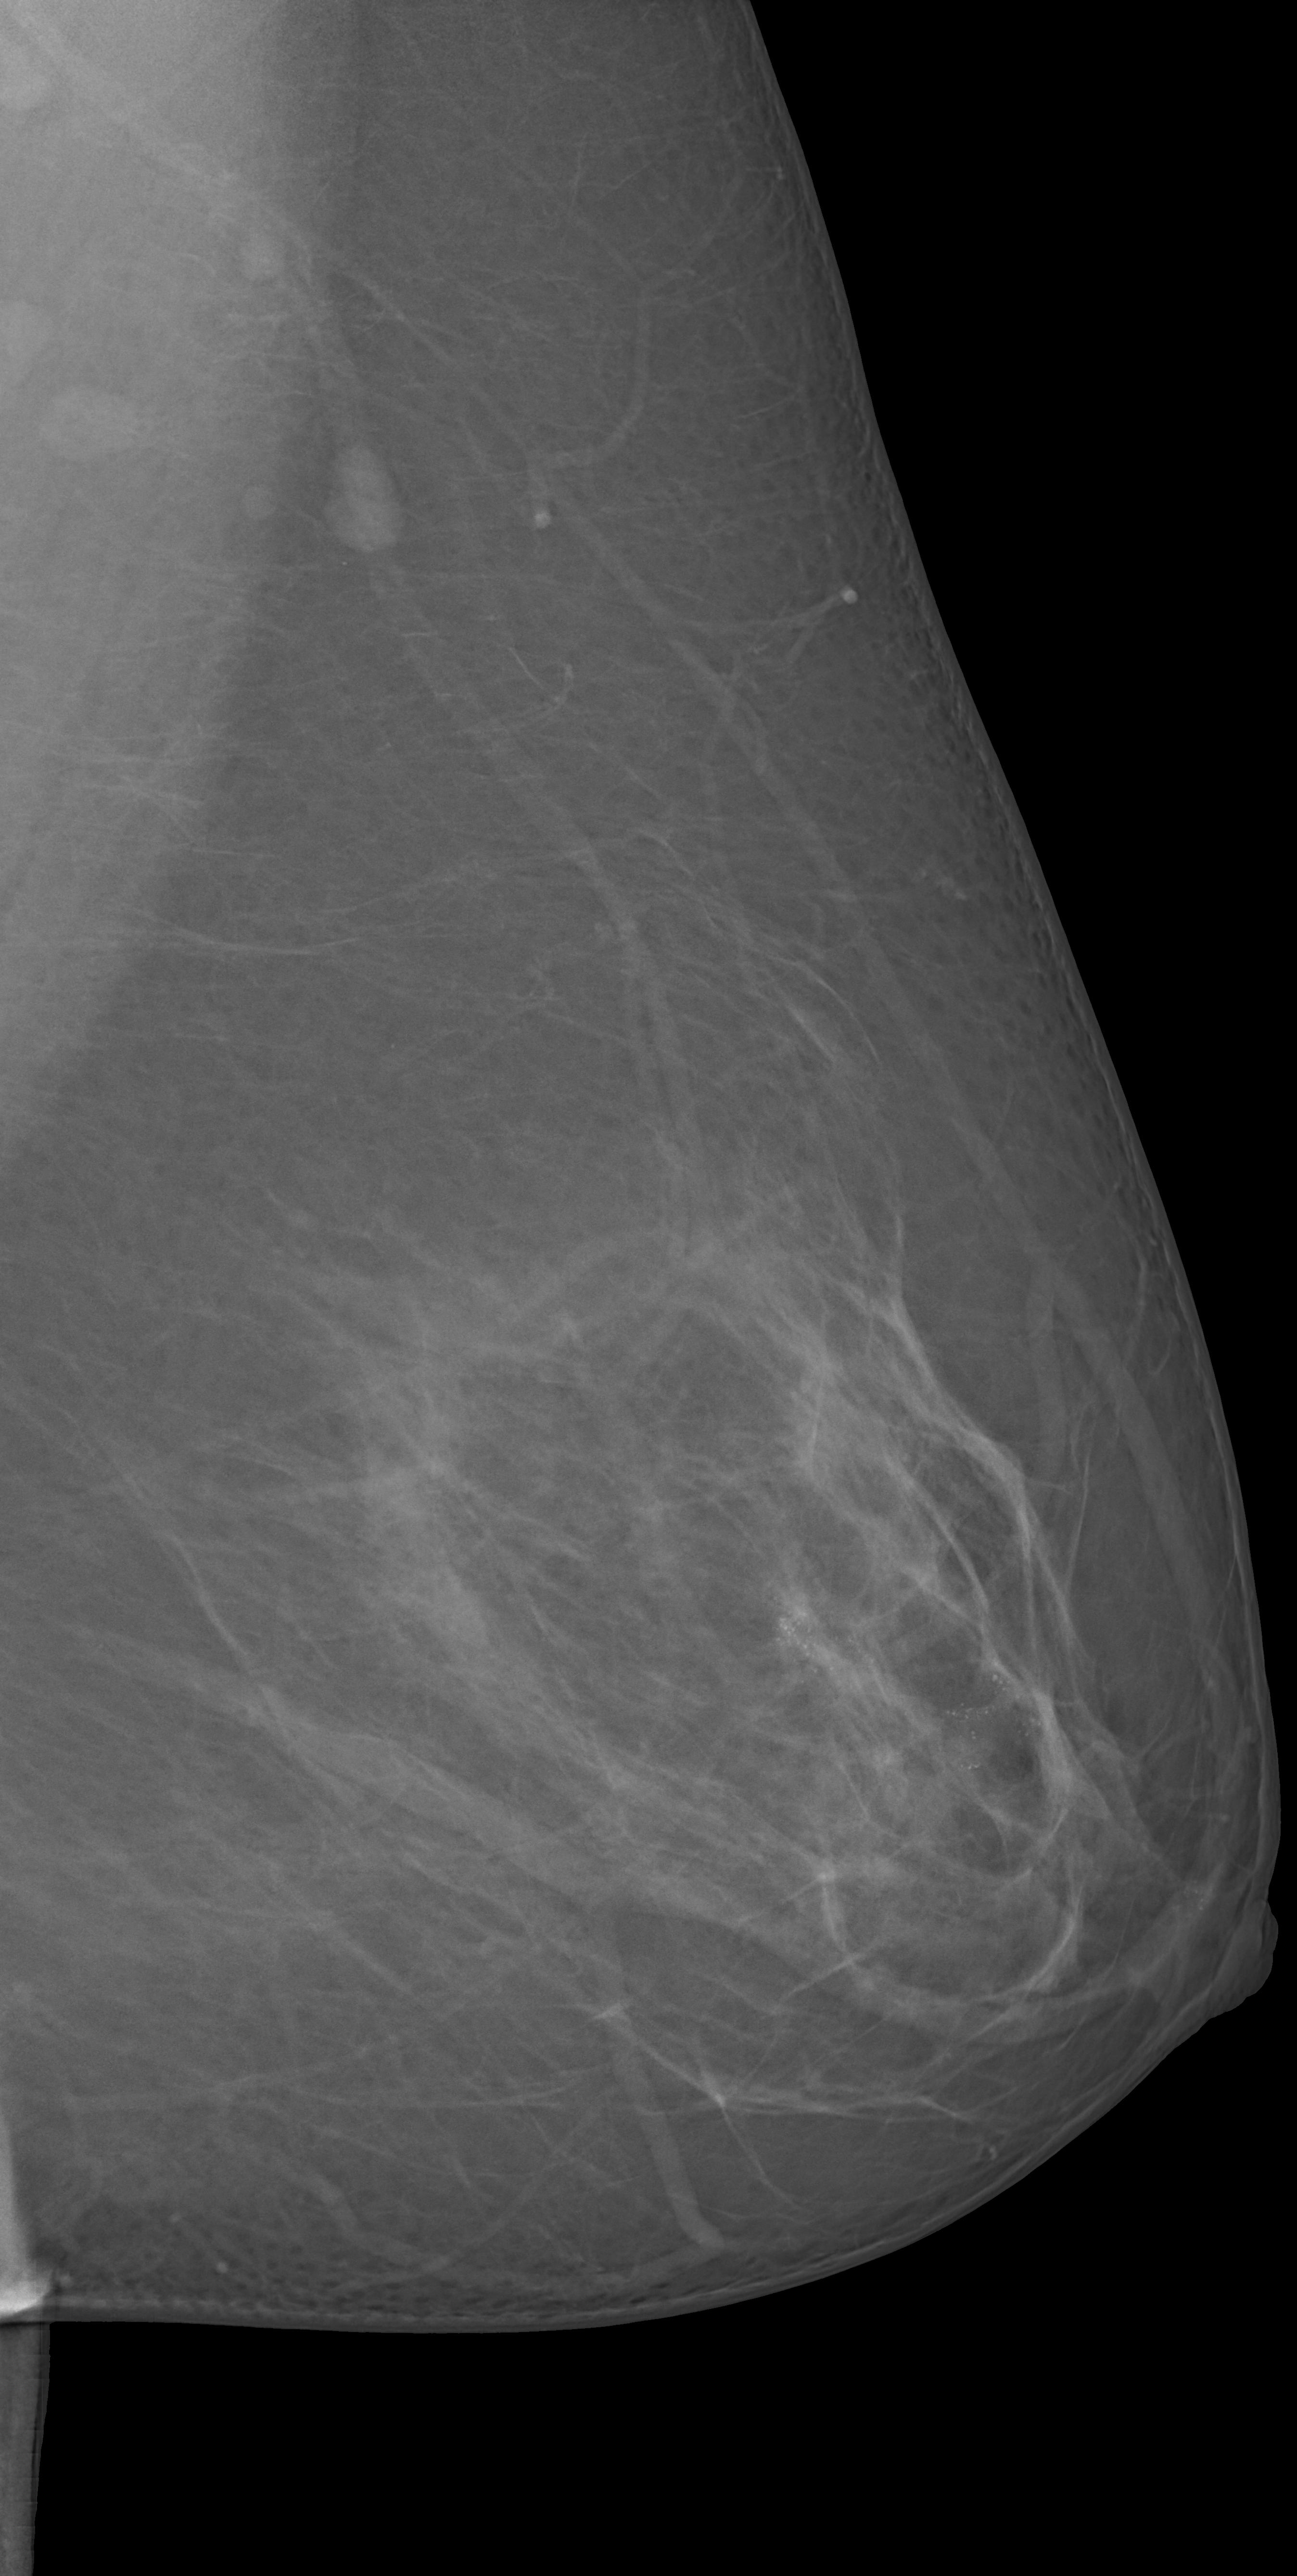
Digital mammography, left breast, mediolateral oblique (MLO) projection.
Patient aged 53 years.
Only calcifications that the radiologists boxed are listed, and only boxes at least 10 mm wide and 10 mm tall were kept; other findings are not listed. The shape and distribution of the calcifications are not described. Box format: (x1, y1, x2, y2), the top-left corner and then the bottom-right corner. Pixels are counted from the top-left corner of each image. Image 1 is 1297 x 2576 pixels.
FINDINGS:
Marked in image 1: microcalcifications, at (755, 1573, 1052, 1785).
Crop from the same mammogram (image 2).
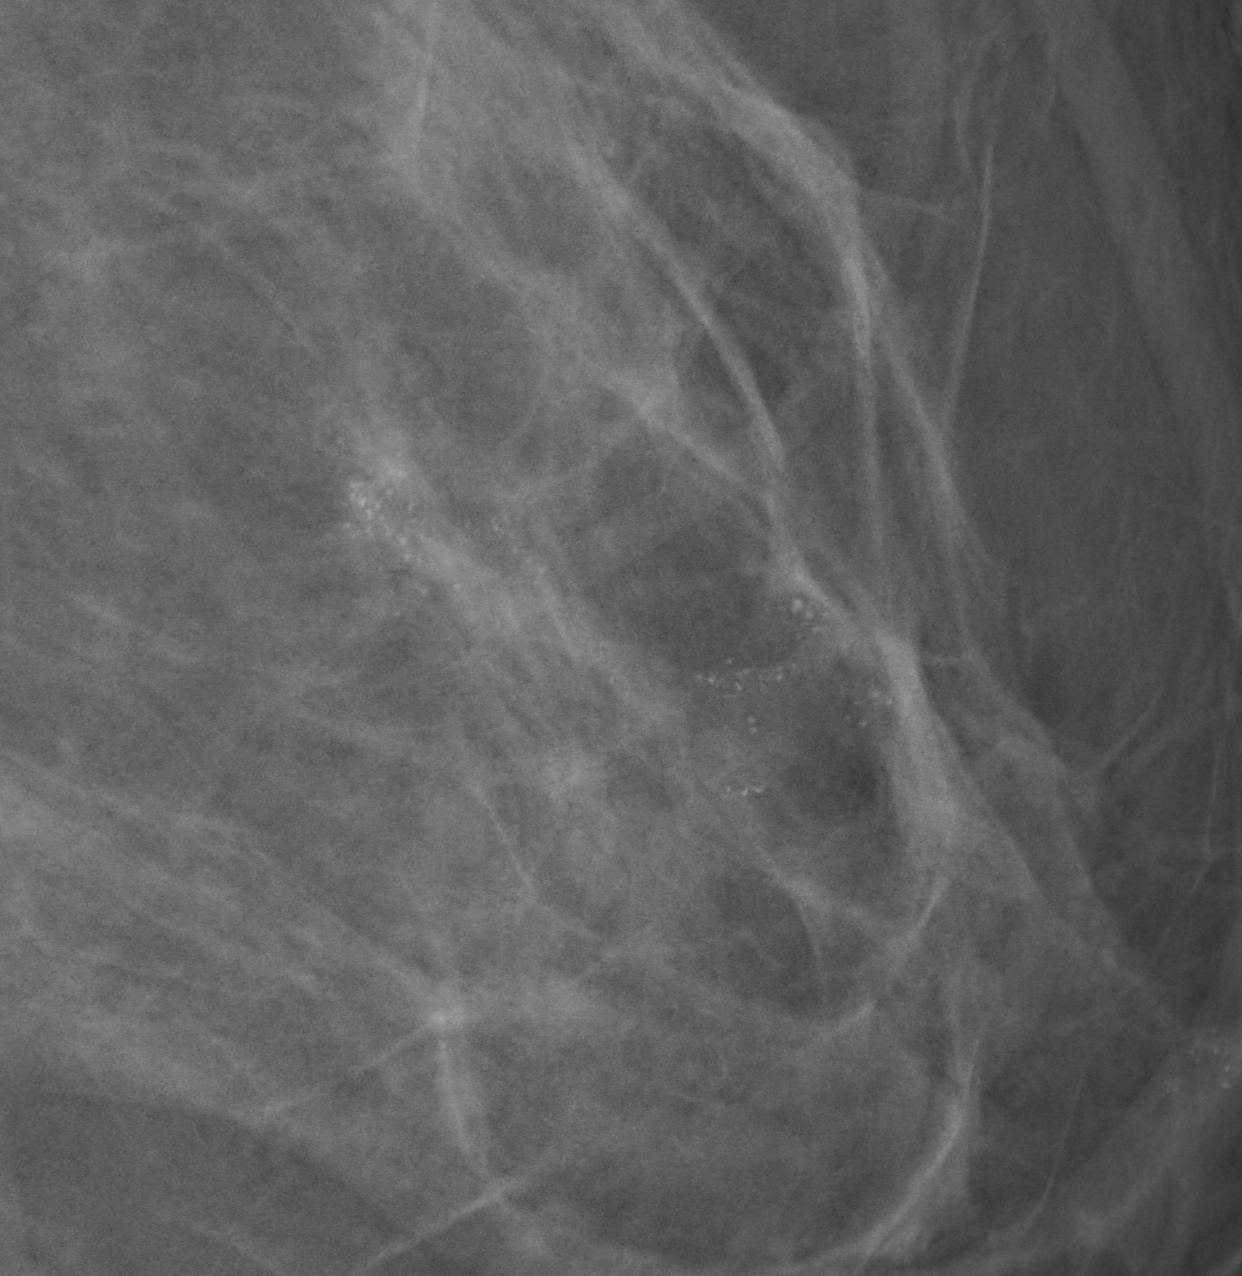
The radiologists marked microcalcifications in image 2: (299, 387, 915, 829).